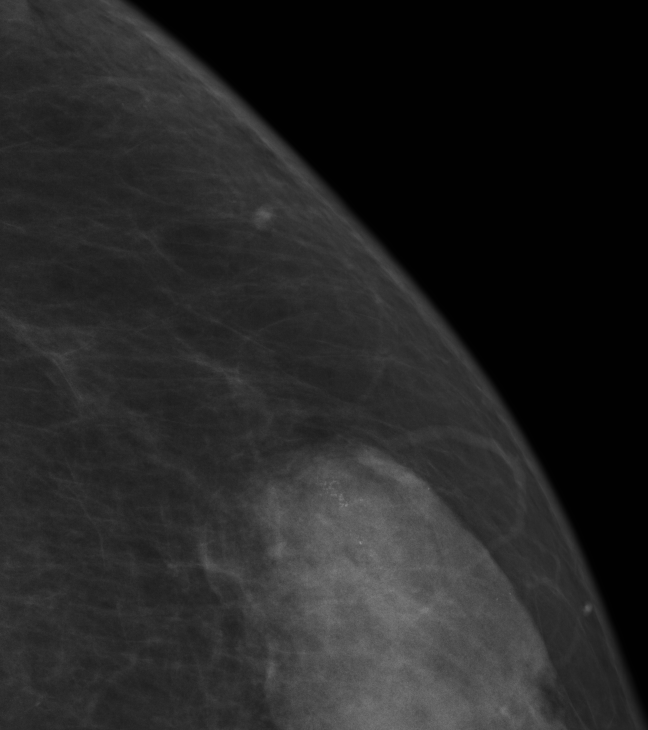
Cropped detail of a digital mammogram.
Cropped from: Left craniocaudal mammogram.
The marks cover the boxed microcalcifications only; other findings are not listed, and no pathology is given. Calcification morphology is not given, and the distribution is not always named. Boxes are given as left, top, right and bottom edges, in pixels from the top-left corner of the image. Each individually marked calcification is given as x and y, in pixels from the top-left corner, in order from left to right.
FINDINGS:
Marked: microcalcifications, at (left=300, top=441, right=392, bottom=565).
The radiologists marked 8 calcifications individually, at (x=320, y=494), (x=325, y=483), (x=332, y=494), (x=334, y=481), (x=340, y=496), (x=346, y=505), (x=360, y=542), (x=361, y=500).